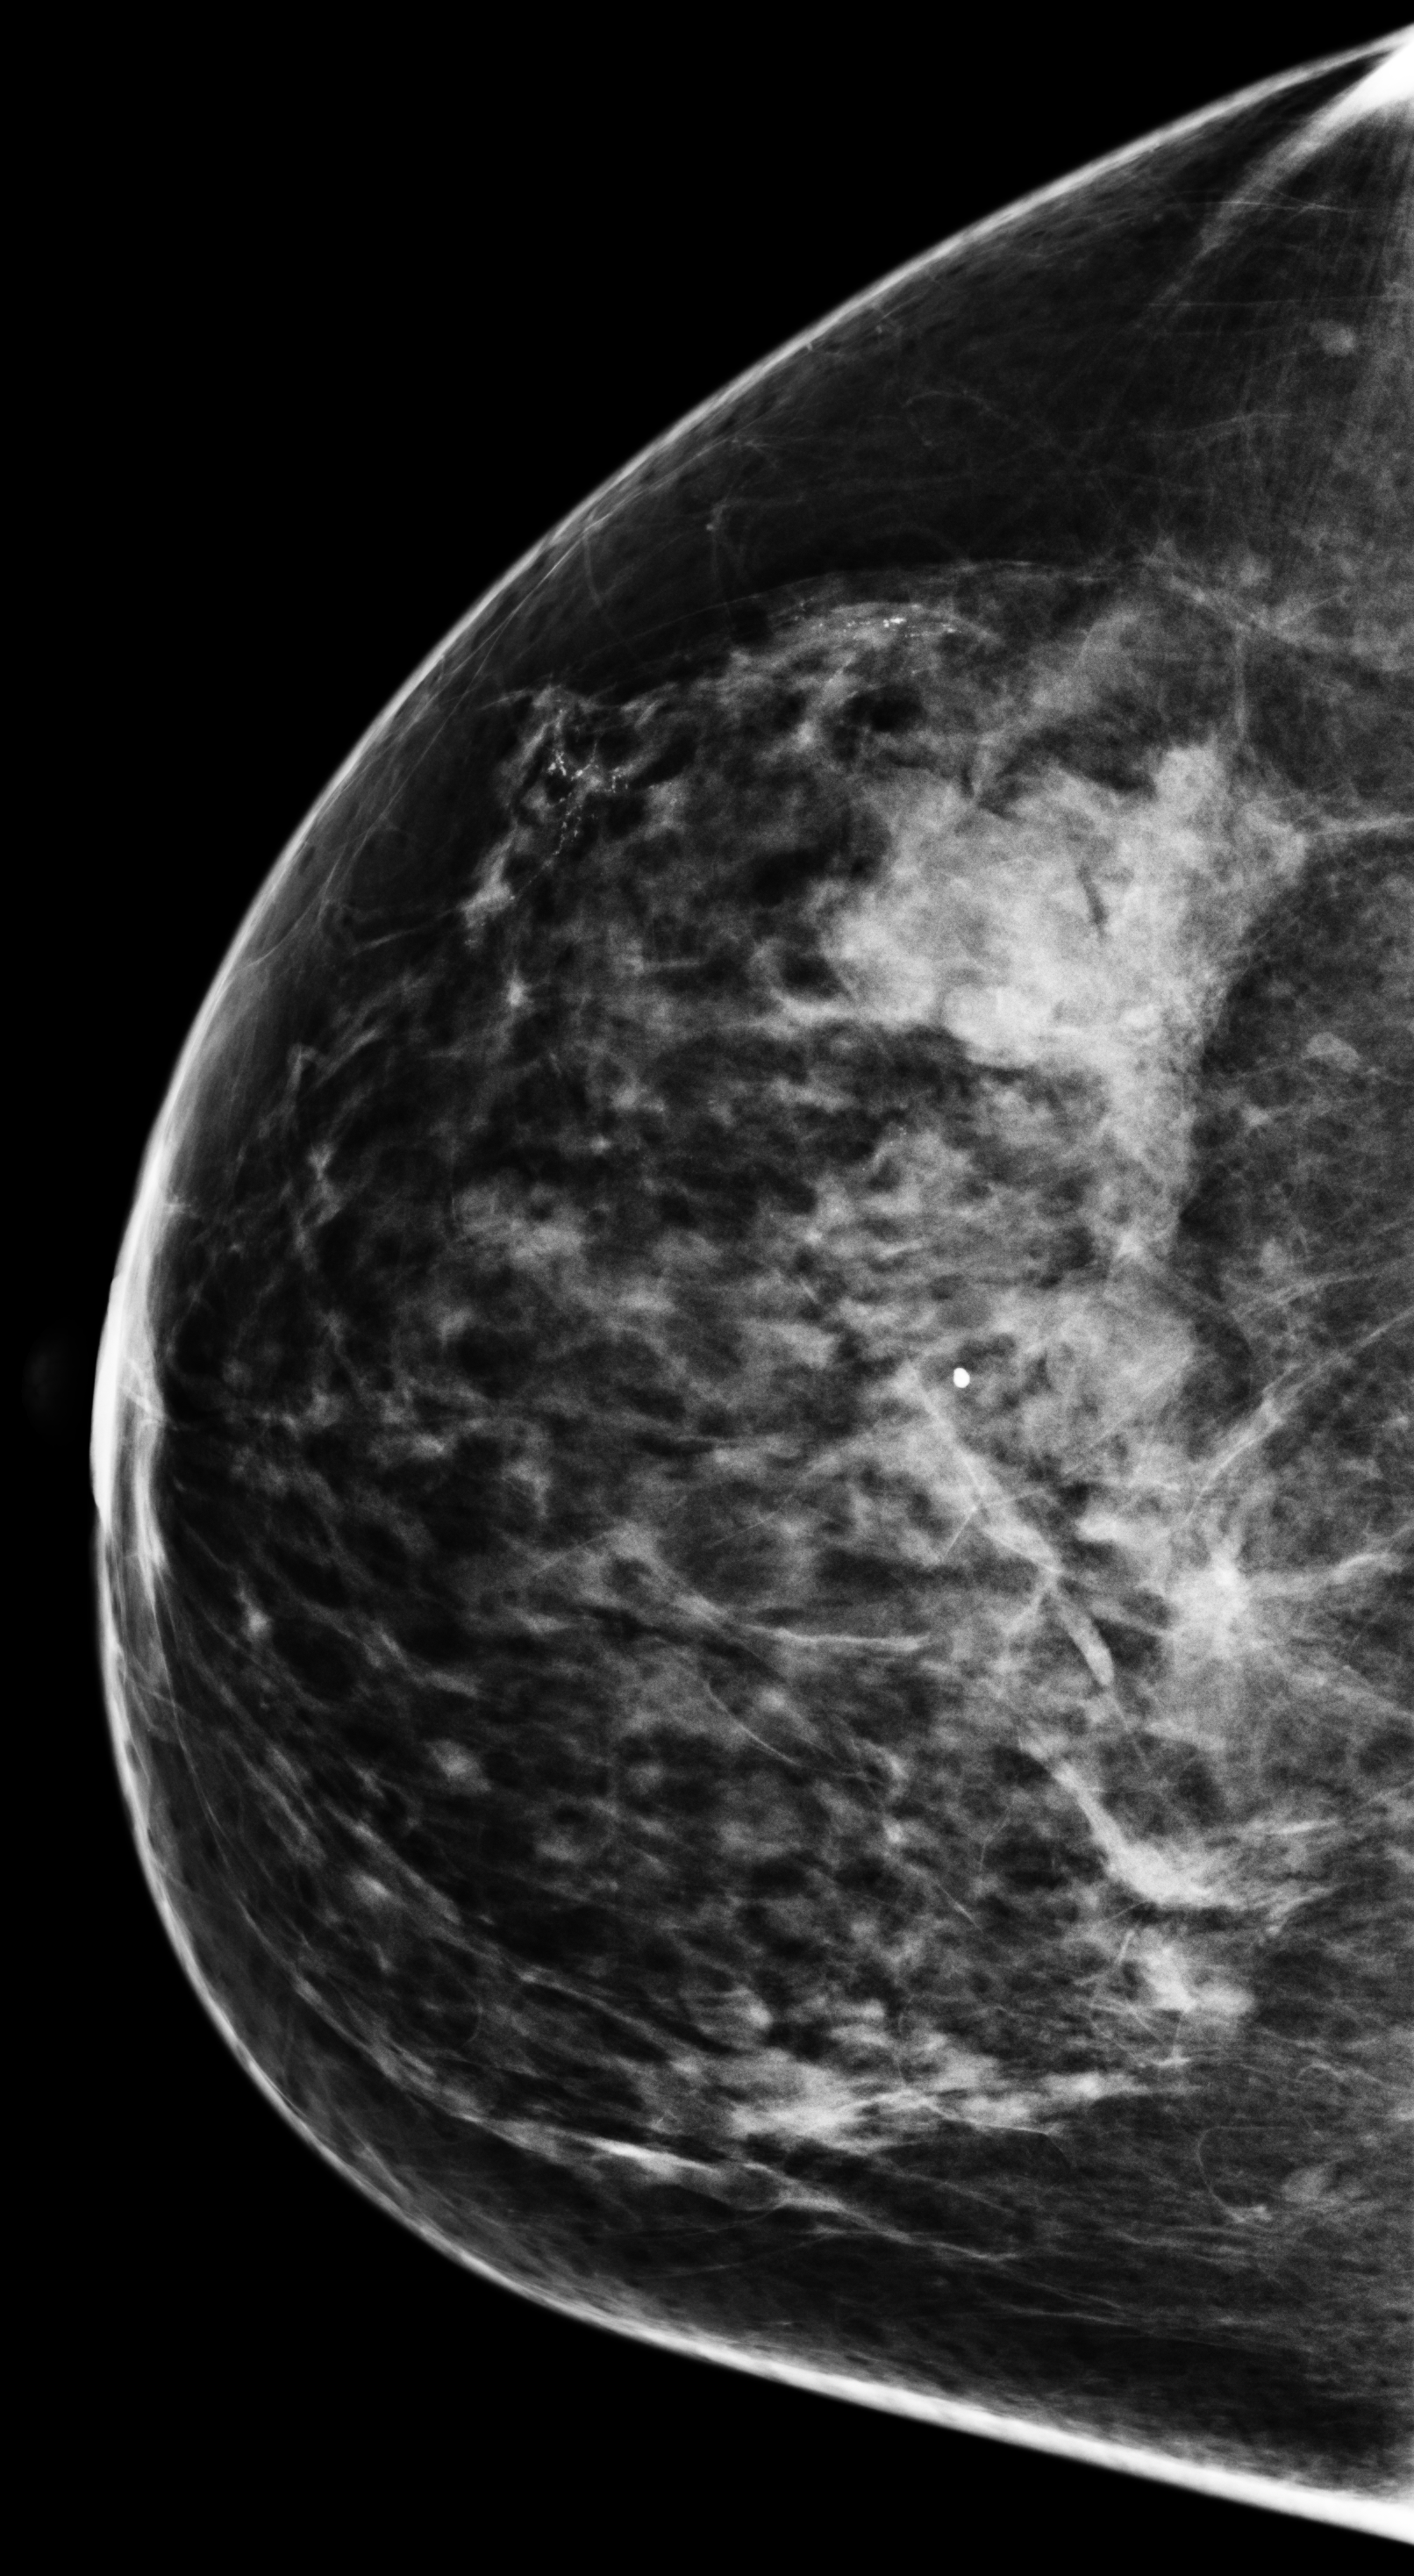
Digital mammography, right breast, CC projection.
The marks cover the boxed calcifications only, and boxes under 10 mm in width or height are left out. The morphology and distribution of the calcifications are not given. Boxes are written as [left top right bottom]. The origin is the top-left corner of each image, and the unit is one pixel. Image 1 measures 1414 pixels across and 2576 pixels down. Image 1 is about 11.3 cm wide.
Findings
The radiologists marked microcalcifications in image 1: [481 683 681 916] and [739 570 975 727].
The boxes measure about 16 x 19 mm and 19 x 13 mm (width x height).
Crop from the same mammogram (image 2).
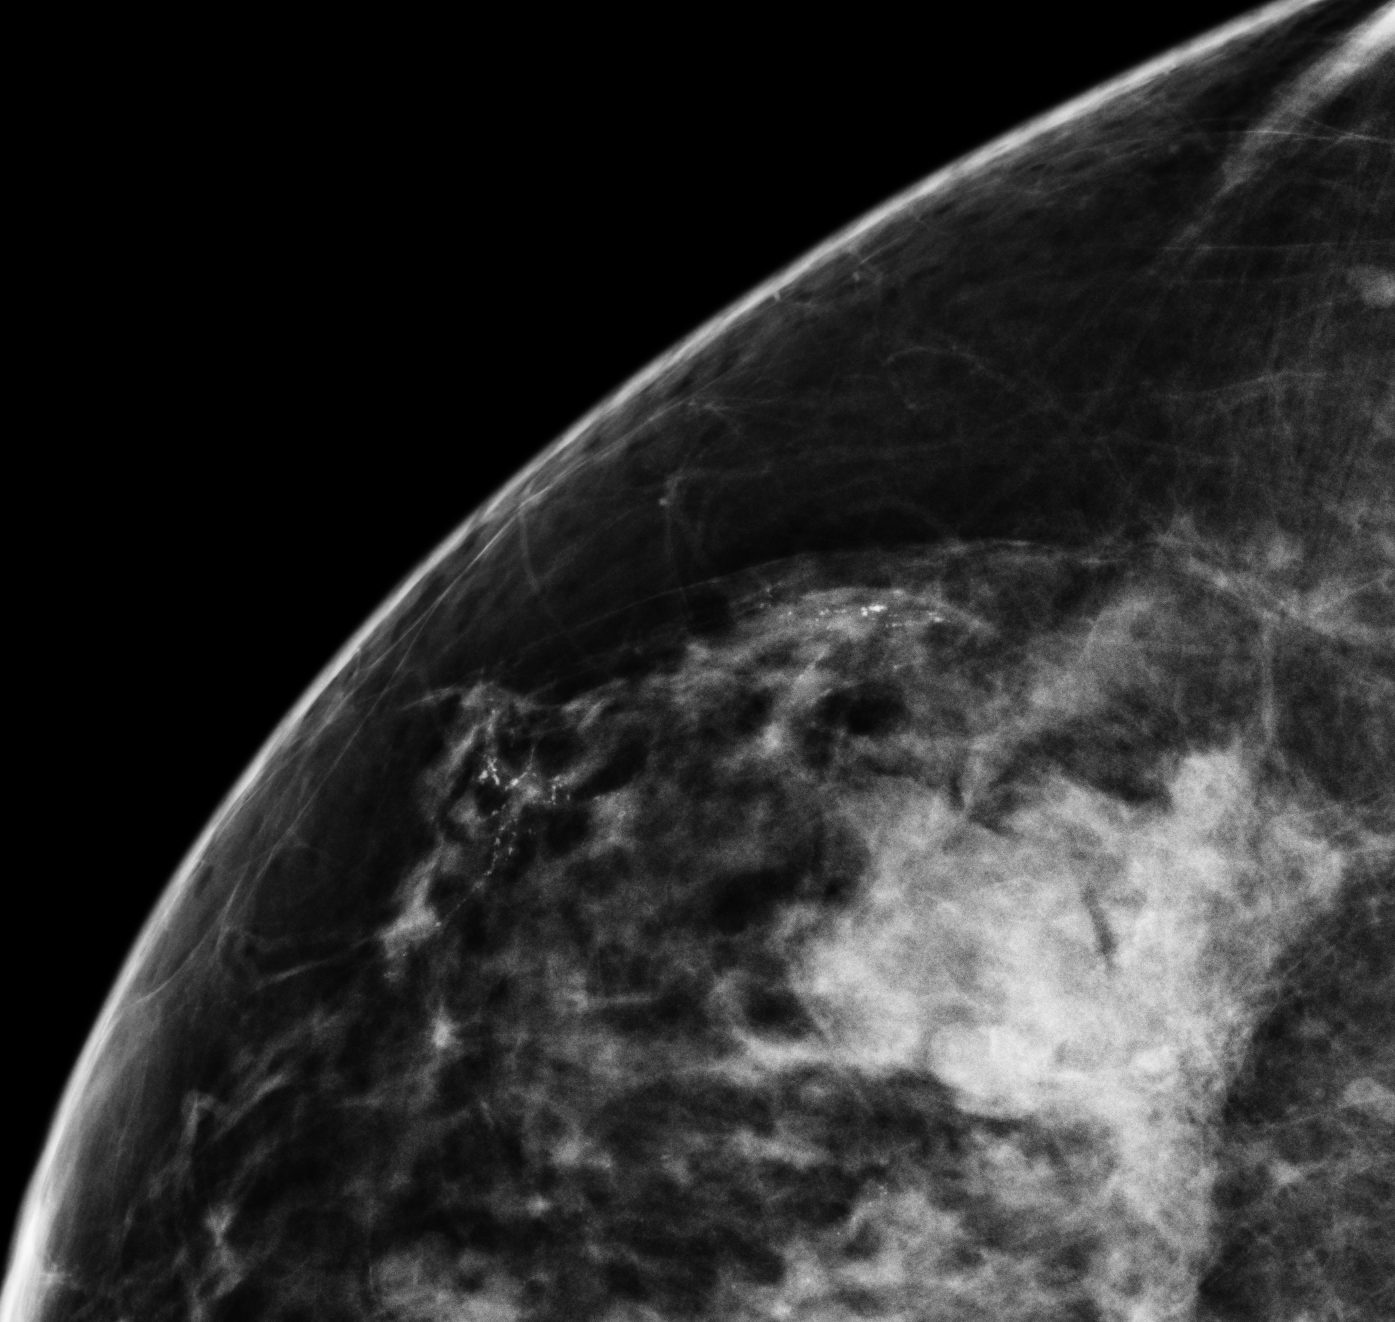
The radiologists marked microcalcifications in image 2: [402 680 630 945] and [697 551 965 730].